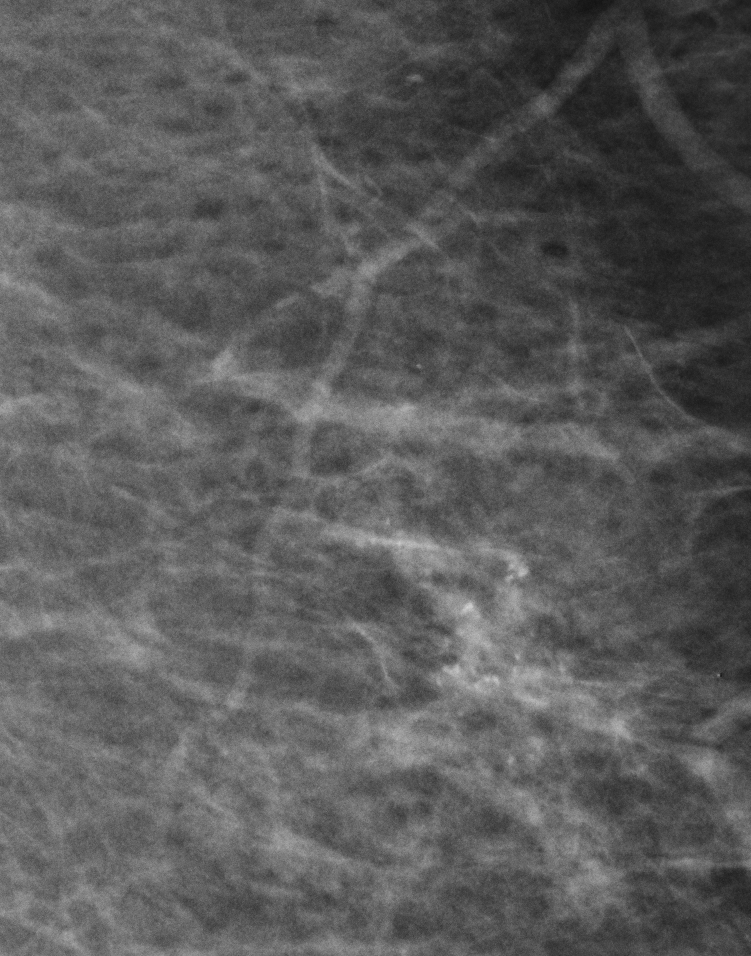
Close-up crop from a mammogram.
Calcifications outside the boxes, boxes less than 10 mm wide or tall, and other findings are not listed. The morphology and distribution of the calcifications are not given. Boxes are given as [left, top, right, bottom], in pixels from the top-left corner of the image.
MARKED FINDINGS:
Microcalcifications are marked (one box): [393, 557, 610, 774].